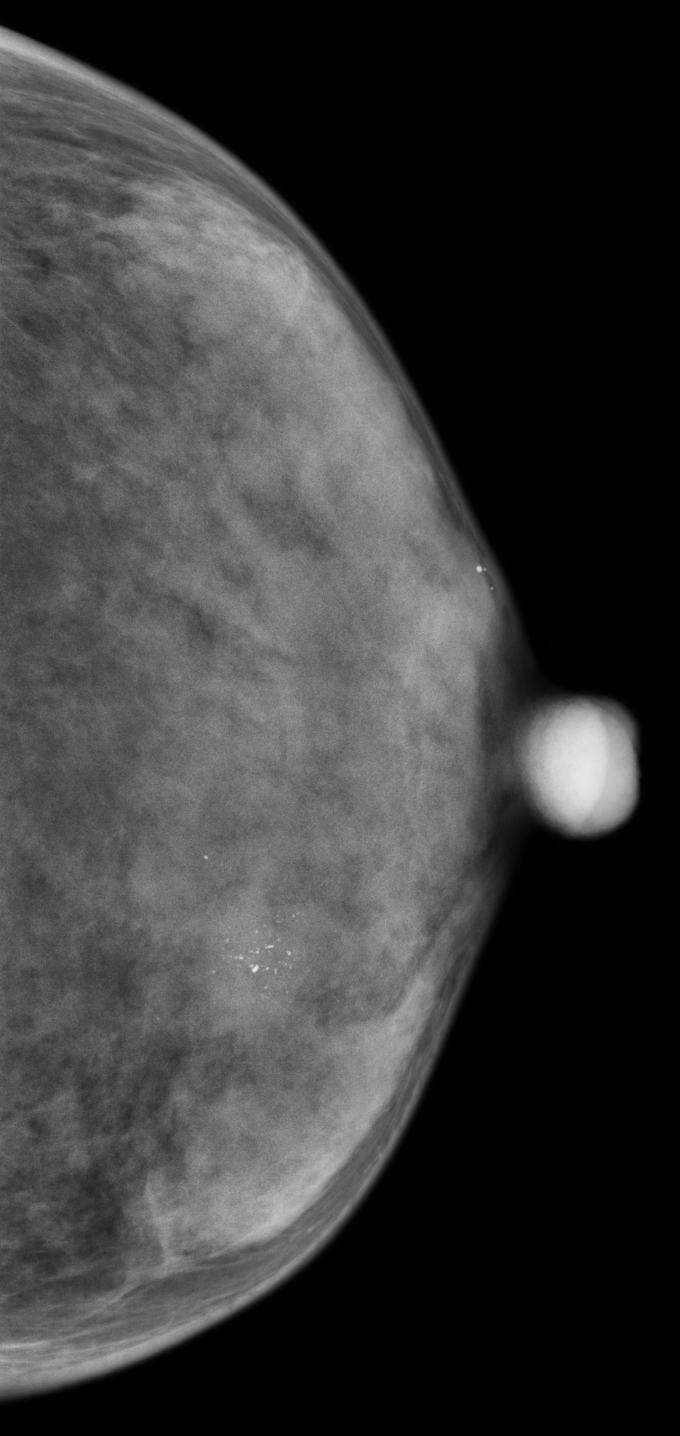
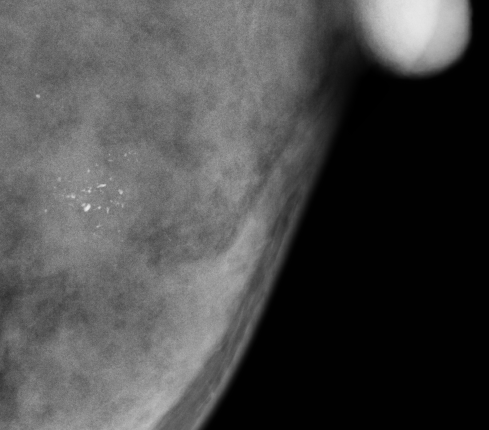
Mammogram of the left breast, craniocaudal view.
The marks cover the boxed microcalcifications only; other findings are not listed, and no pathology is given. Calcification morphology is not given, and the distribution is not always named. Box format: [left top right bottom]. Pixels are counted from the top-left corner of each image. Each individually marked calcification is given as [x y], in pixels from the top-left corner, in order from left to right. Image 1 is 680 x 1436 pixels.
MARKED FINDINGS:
In image 1, one box marks a cluster of microcalcifications, at [191 895 333 1006].
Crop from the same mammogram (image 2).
In image 2, one box marks a cluster of microcalcifications, at [23 134 165 245].
18 individual microcalcifications are marked in image 2: [45 210], [59 179], [72 196], [83 190], [87 208], [88 170], [89 191], [96 164], [98 226], [99 207], [102 185], [107 210], [109 154], [110 160], [111 178], [121 192], [122 205], [125 155].